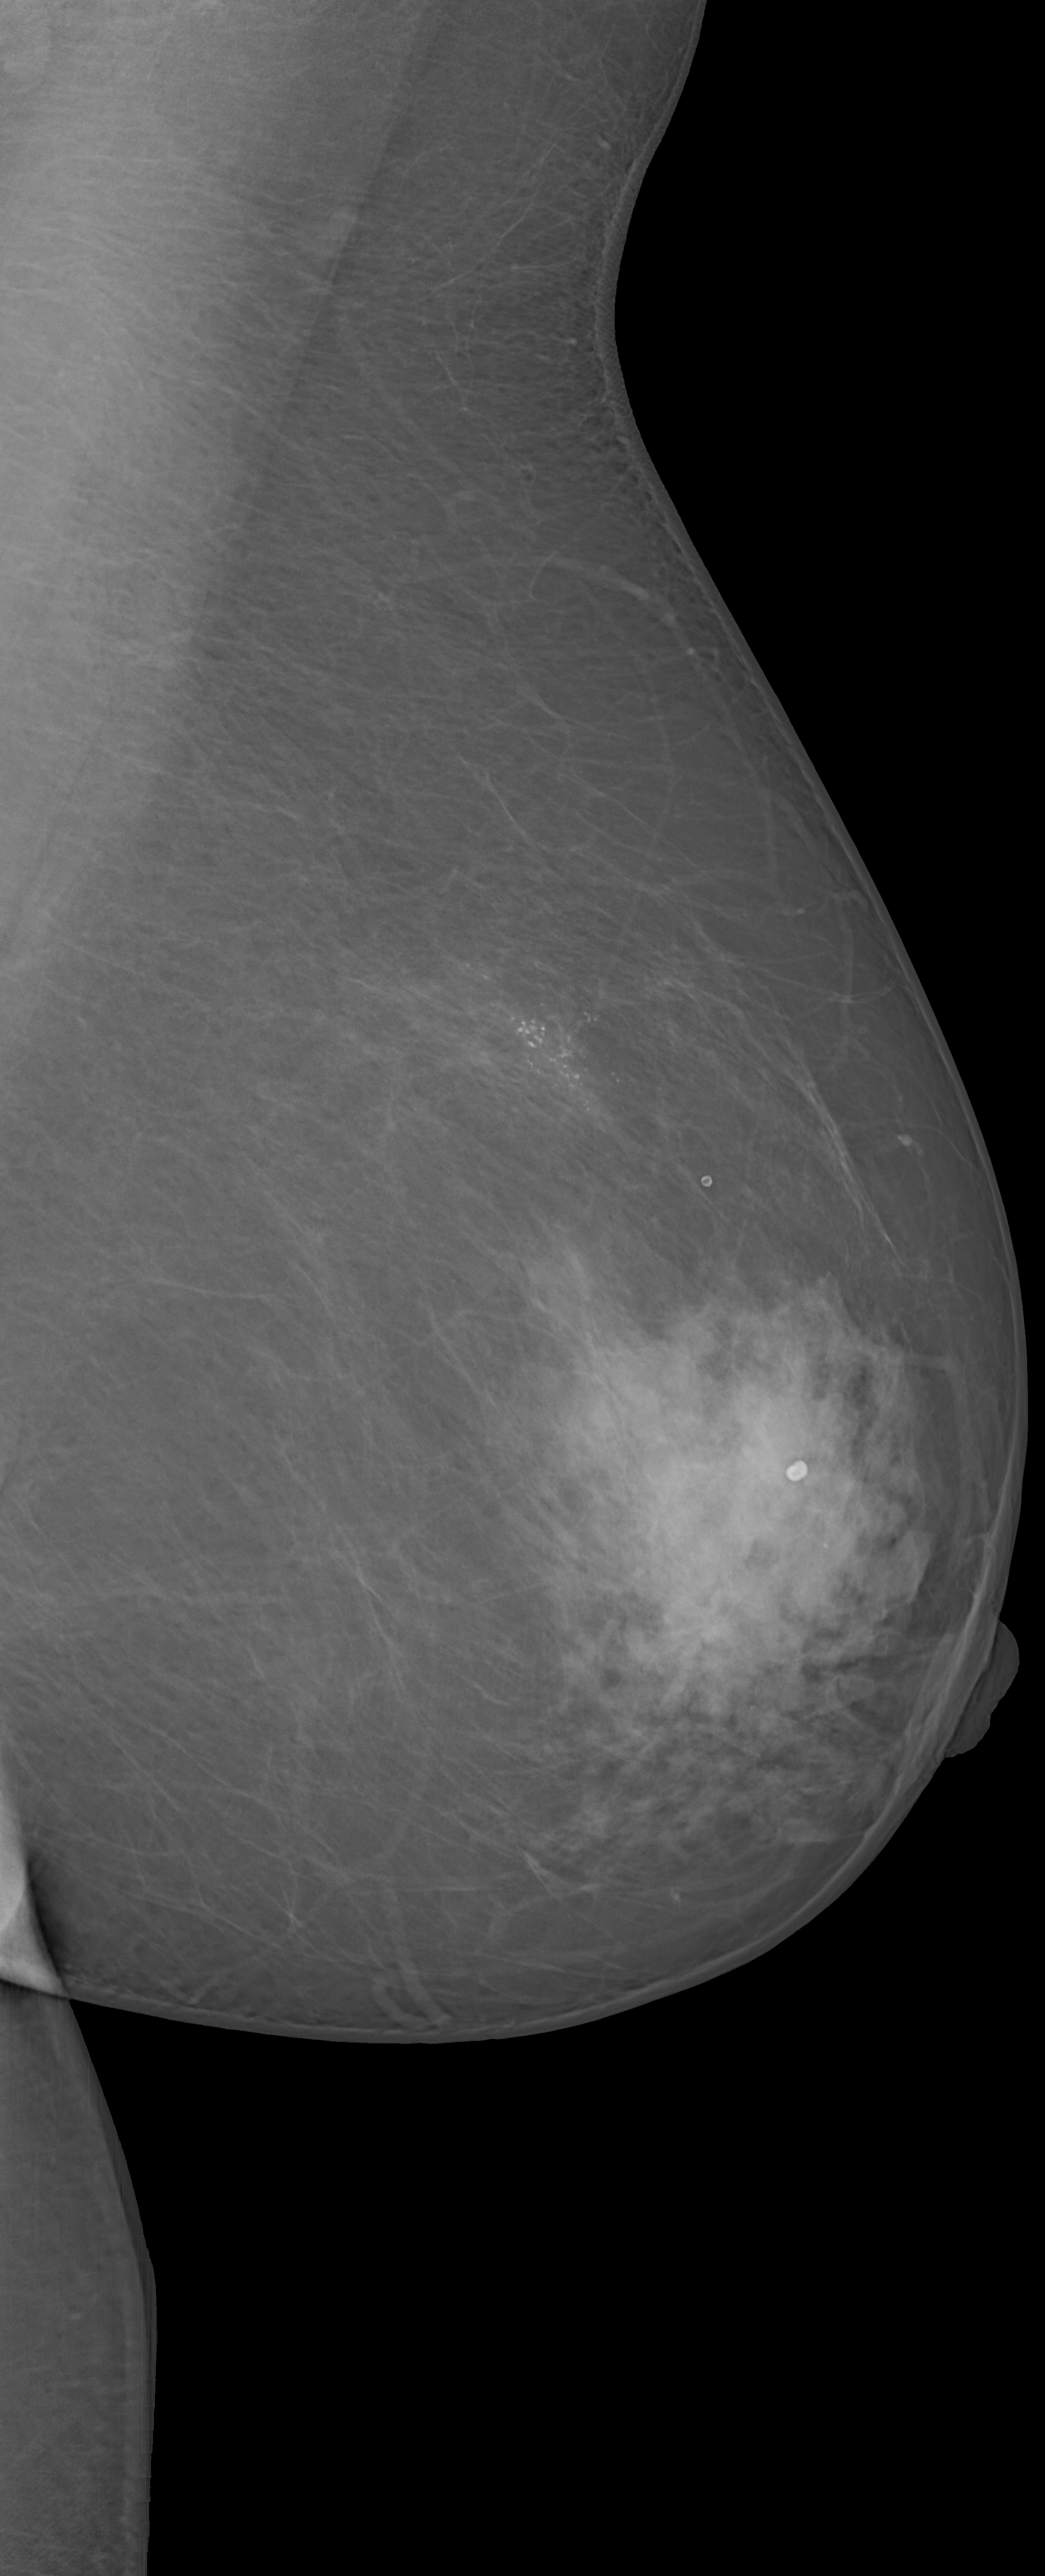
Examination: mammography. Left breast, MLO view.
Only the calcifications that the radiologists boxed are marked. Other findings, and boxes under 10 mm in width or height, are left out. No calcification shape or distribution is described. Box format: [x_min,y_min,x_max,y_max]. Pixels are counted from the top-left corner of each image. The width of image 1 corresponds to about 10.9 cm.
Microcalcifications are marked in image 1 (one box): [451,961,630,1143].
Size of the box: about 19 x 19 mm (width x height).
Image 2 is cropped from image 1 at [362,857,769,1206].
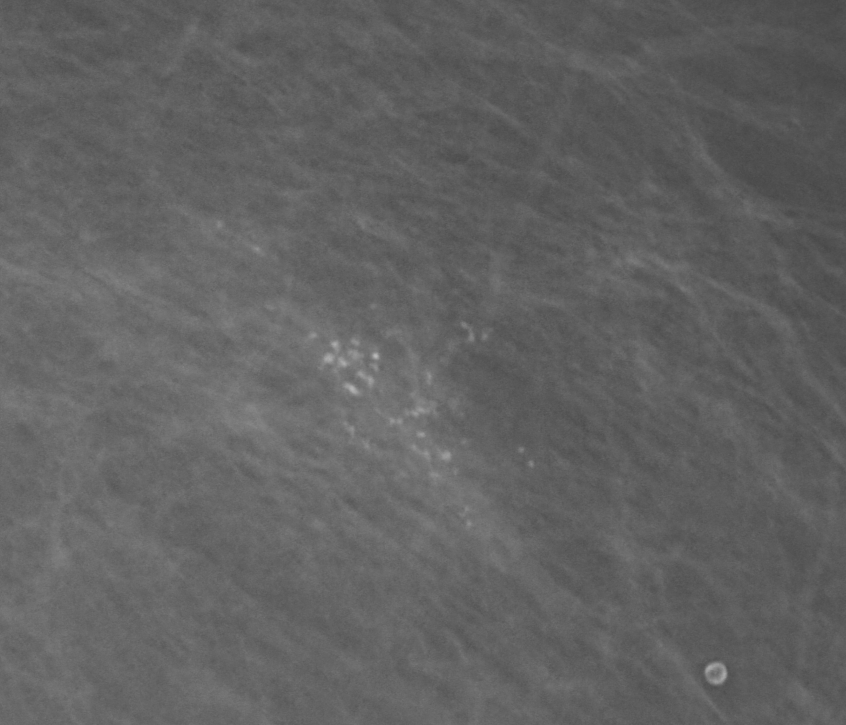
In image 2, the box around the marked calcifications lies at [185,215,557,594].